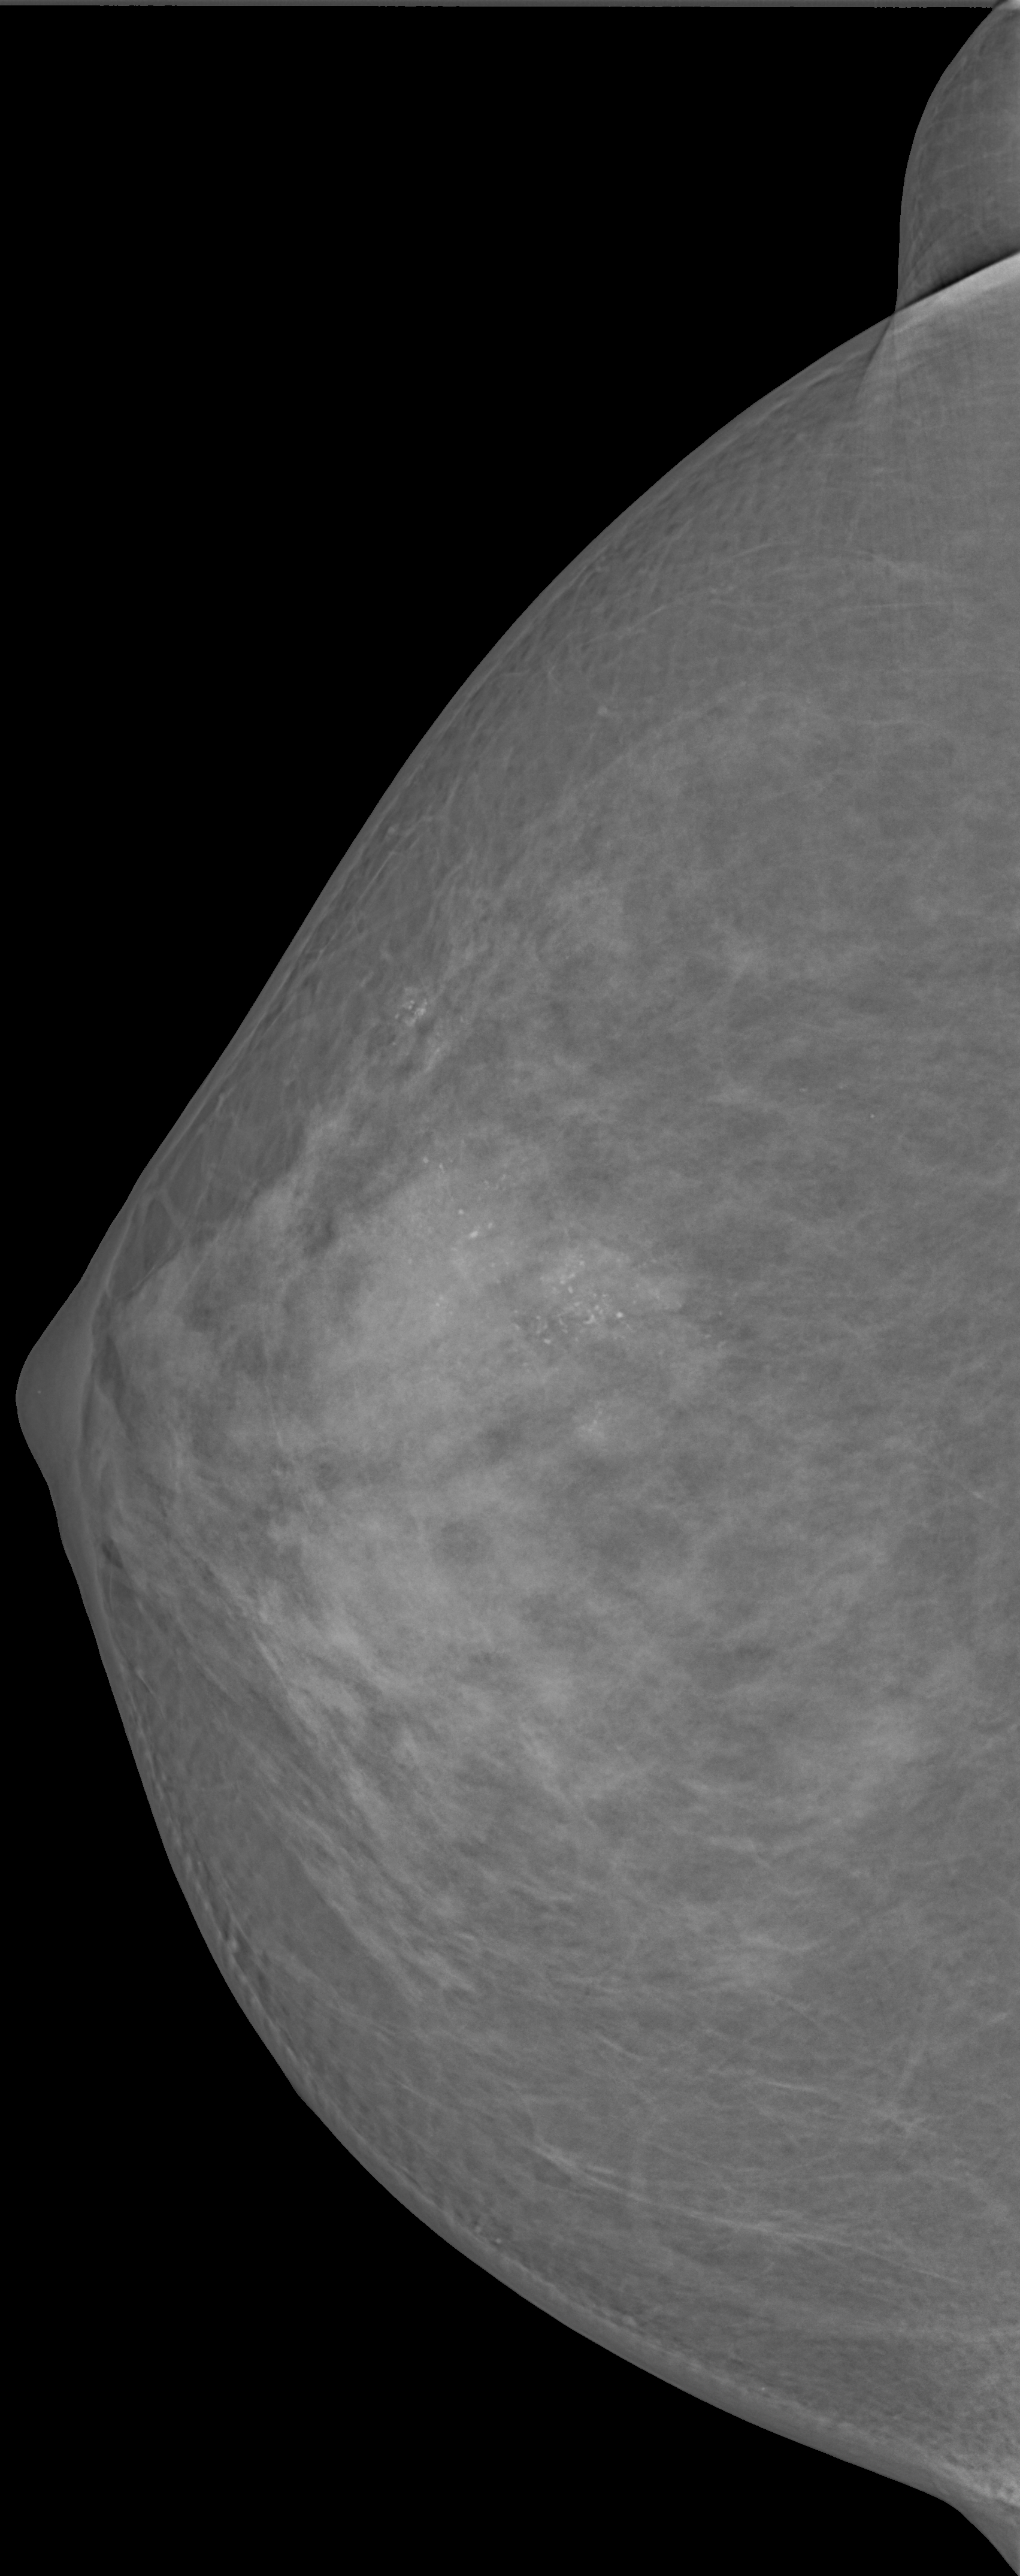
Craniocaudal (CC) view, right breast, digital mammogram.
Mammography unit: Philips.
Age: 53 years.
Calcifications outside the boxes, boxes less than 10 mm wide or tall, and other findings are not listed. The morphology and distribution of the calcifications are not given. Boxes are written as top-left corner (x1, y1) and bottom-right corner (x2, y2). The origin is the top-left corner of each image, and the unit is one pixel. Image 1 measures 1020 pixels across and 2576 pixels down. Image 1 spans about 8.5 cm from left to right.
Calcifications are marked in image 1 (one box): {"x1": 347, "y1": 959, "x2": 767, "y2": 1495}.
Size of the box: about 35 x 45 mm (width x height).
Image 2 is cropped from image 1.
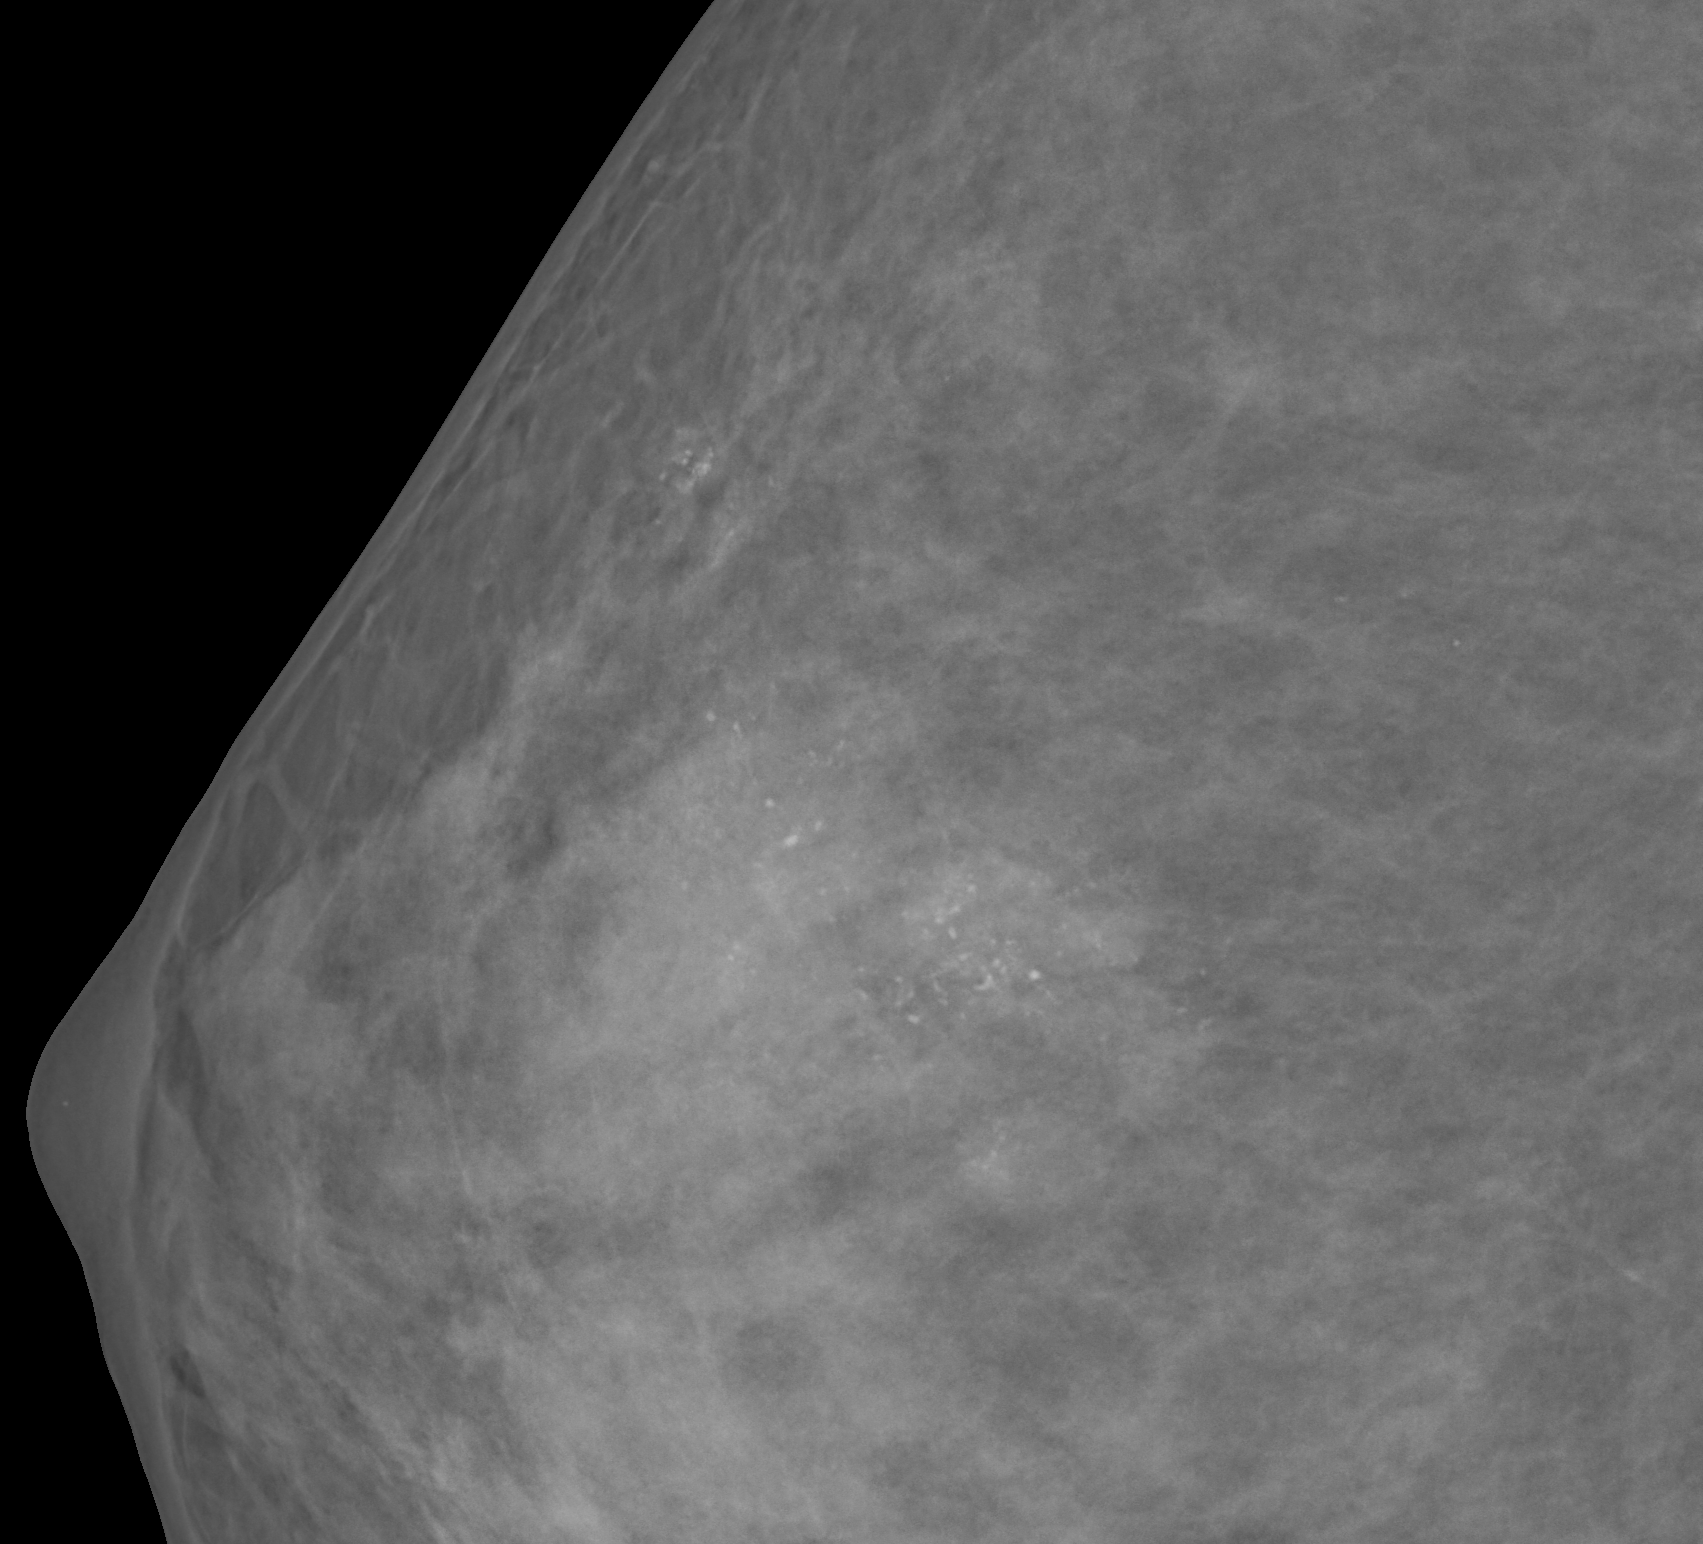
In image 2, the box around the marked calcifications lies at {"x1": 580, "y1": 381, "x2": 1281, "y2": 1276}.